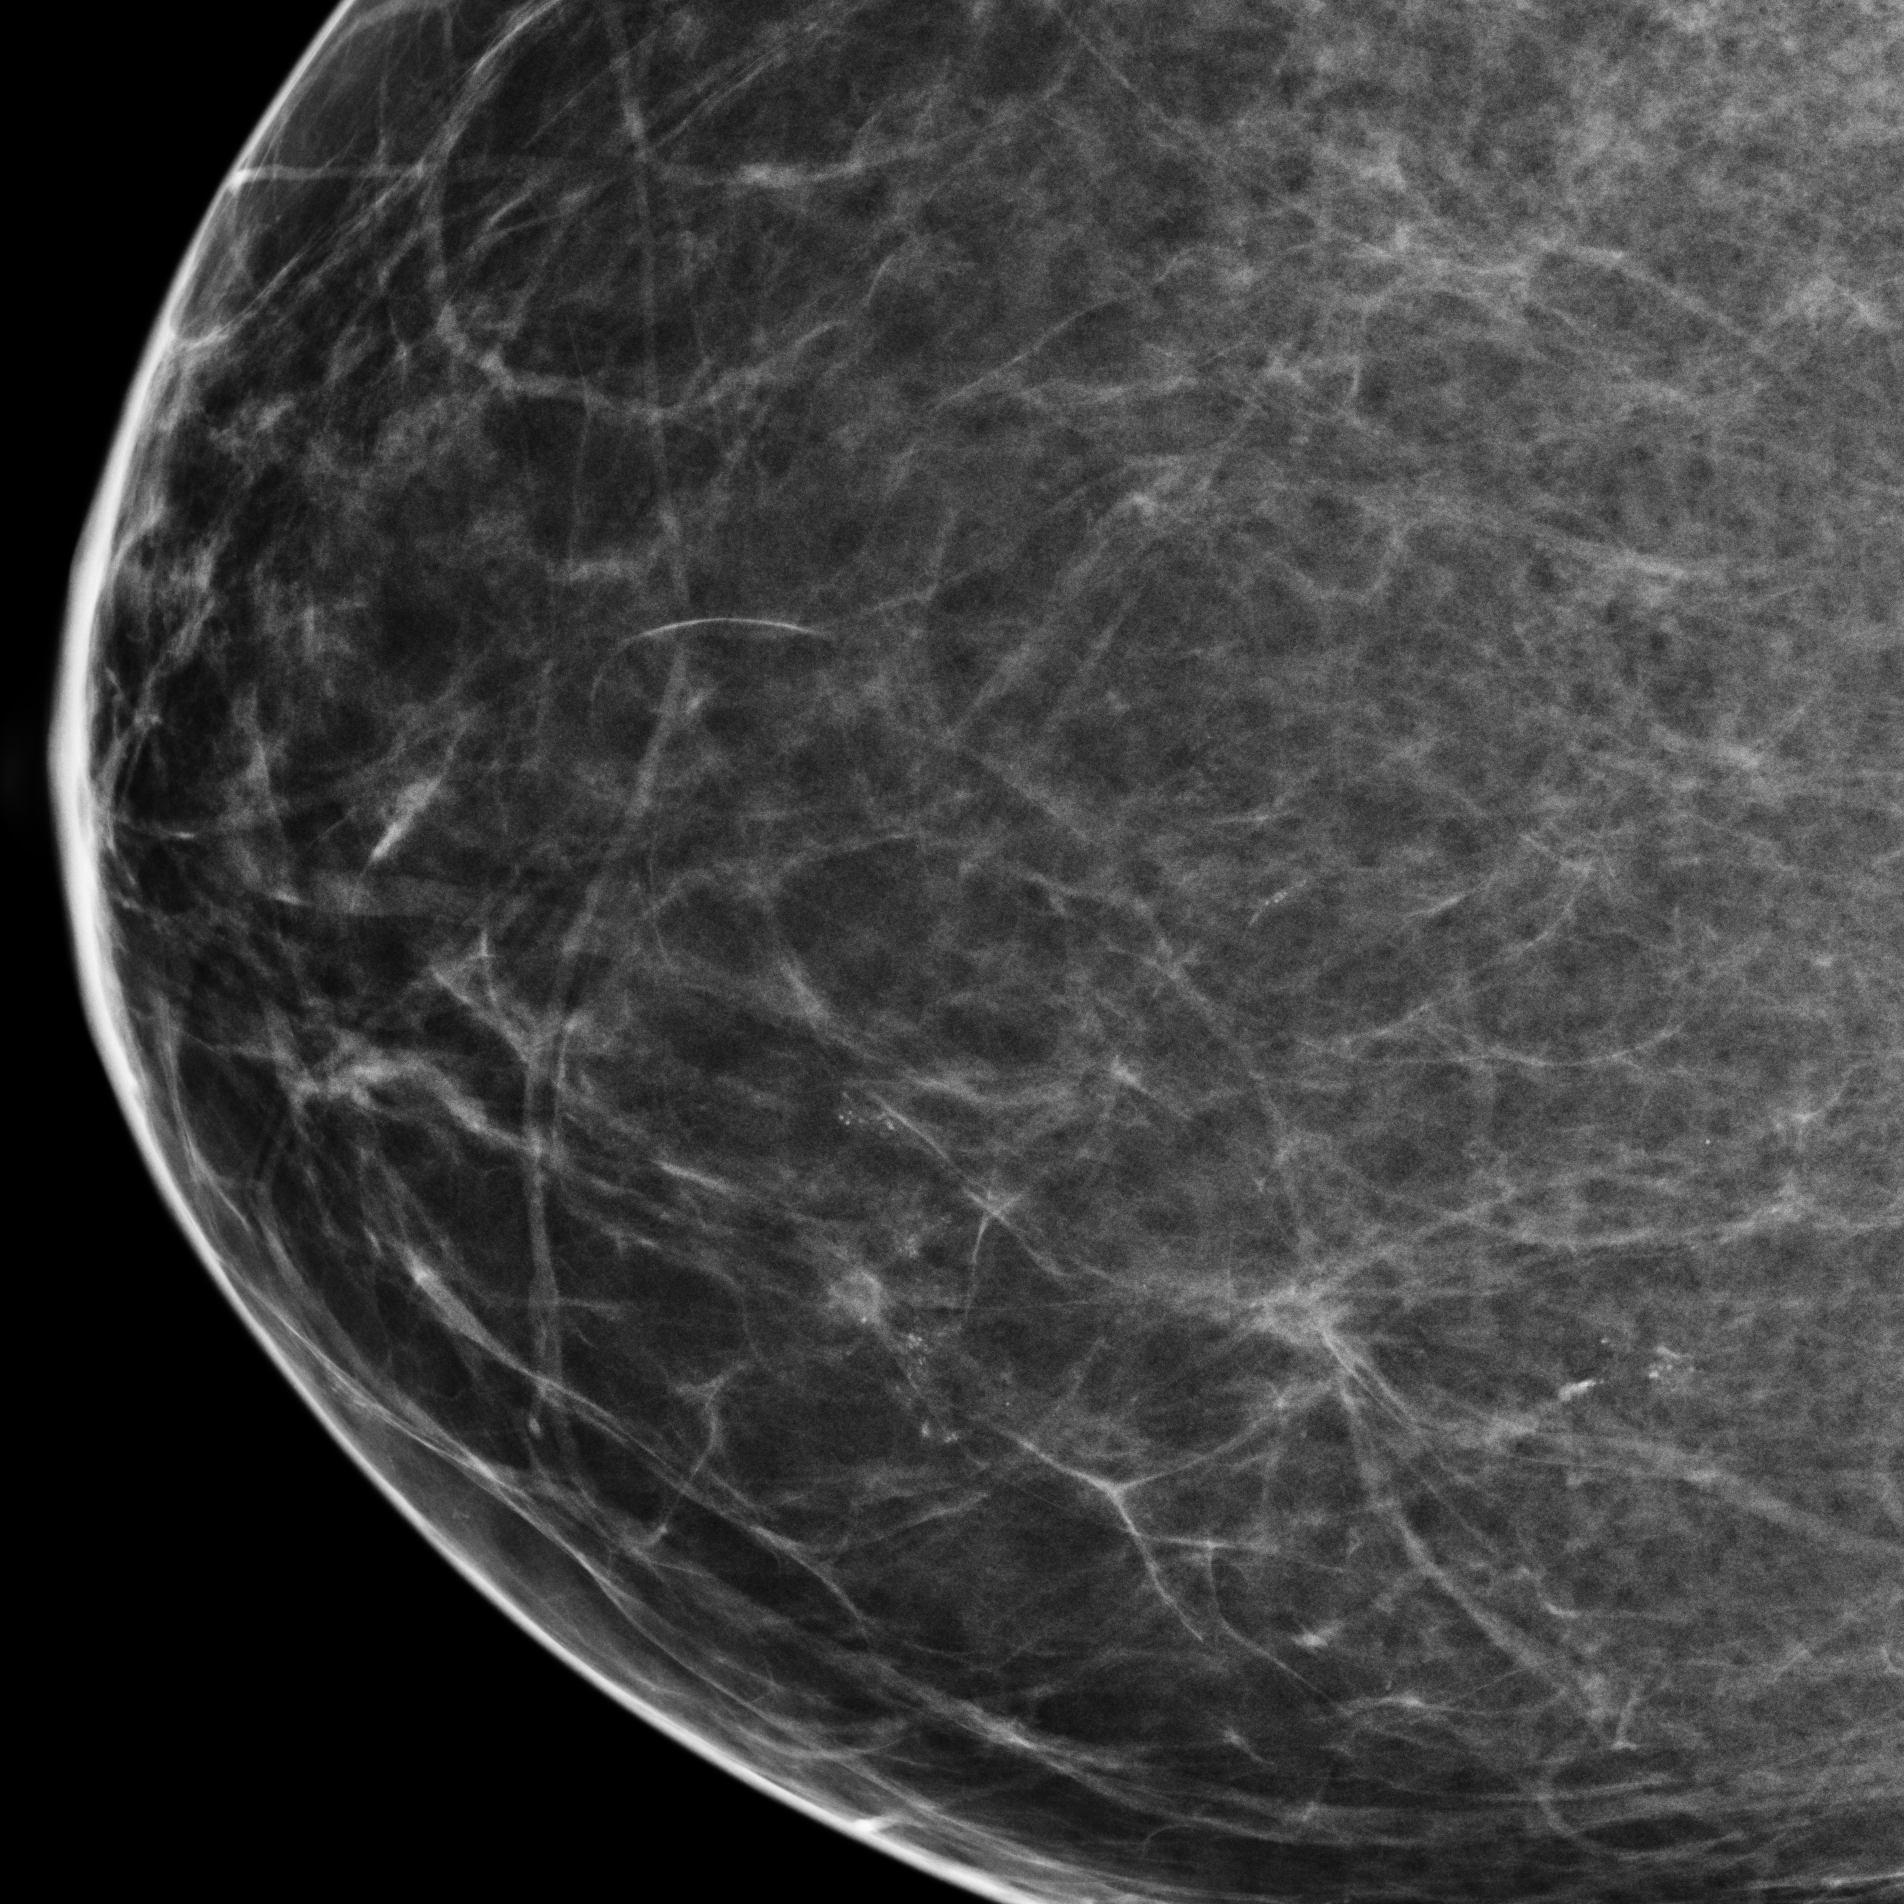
Close-up crop from a mammogram.
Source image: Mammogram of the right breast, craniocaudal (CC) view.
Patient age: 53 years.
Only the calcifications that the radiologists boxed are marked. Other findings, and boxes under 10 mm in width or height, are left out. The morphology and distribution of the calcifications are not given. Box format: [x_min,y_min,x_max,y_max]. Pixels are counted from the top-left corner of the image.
In the image, one box marks microcalcifications, at [302,945,1761,1661].